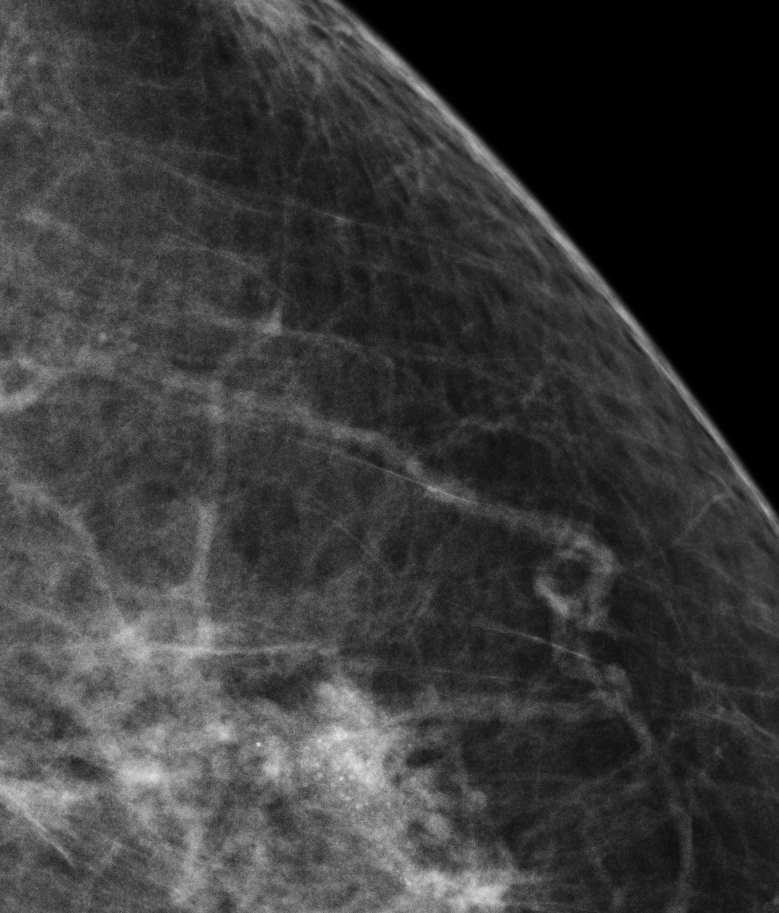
Close-up crop from a mammogram.
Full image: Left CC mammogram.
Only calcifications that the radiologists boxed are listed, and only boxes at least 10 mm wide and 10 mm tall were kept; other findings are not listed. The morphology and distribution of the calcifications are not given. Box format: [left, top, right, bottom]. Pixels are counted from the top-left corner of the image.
Marked: microcalcifications, at [189, 664, 434, 852].